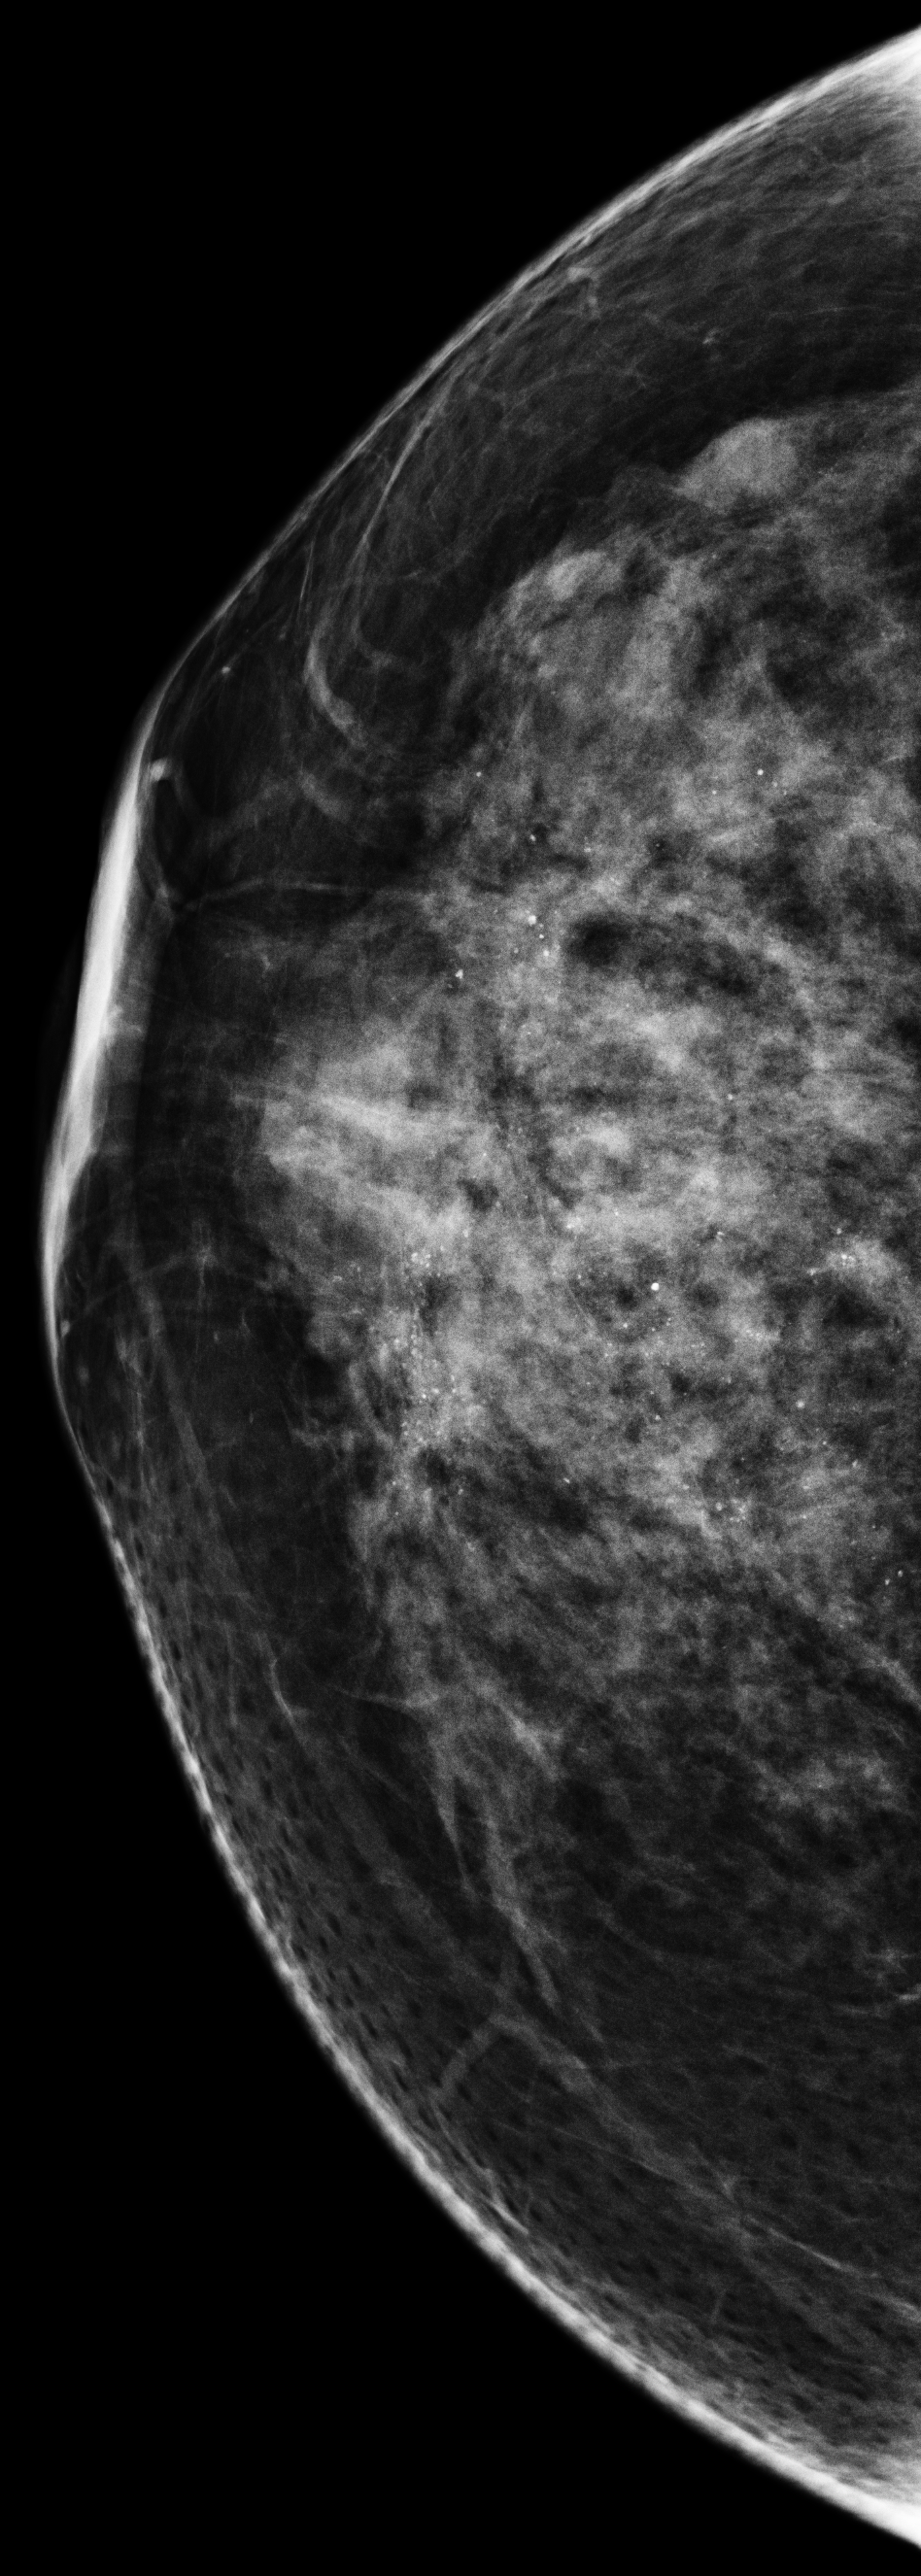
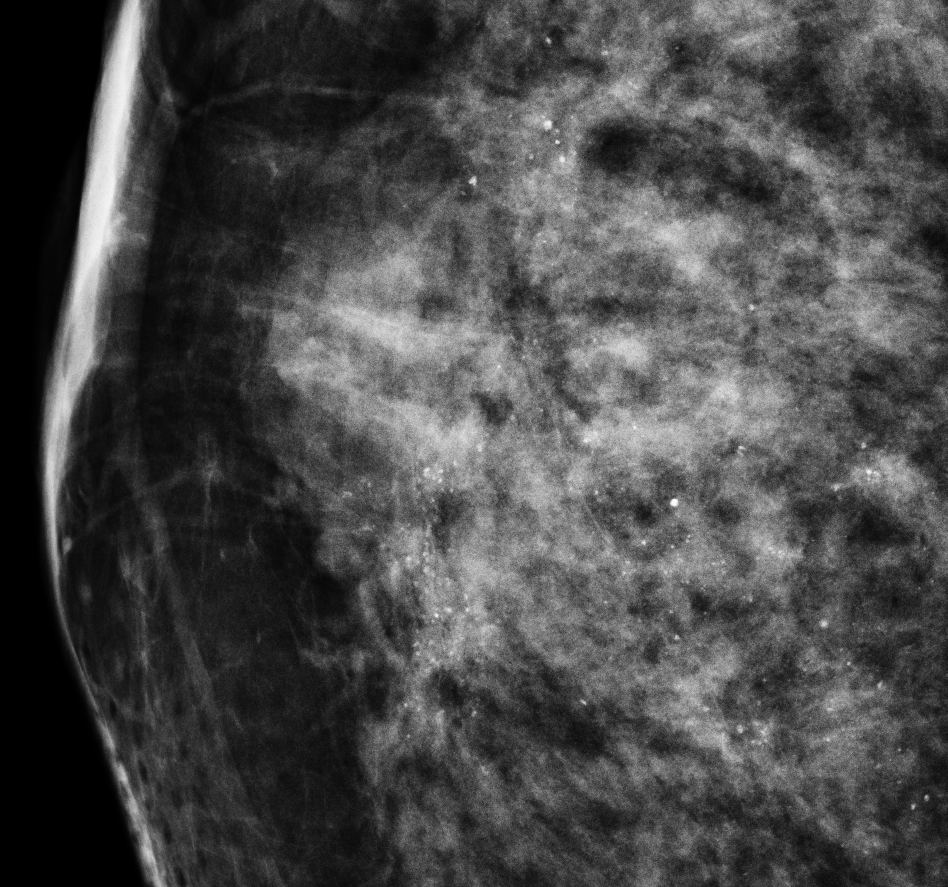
This is the craniocaudal (CC) view of the right breast.
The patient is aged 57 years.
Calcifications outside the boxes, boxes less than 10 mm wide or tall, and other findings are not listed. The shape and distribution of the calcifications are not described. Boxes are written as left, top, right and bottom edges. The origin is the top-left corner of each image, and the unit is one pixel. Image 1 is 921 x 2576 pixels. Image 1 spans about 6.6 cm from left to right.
Microcalcifications are marked in image 1 (one box): {"left": 335, "top": 1163, "right": 573, "bottom": 1569}.
Size of the box: about 17 x 29 mm (width x height).
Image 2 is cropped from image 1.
The radiologists marked microcalcifications in image 2: {"left": 345, "top": 375, "right": 590, "bottom": 793}.